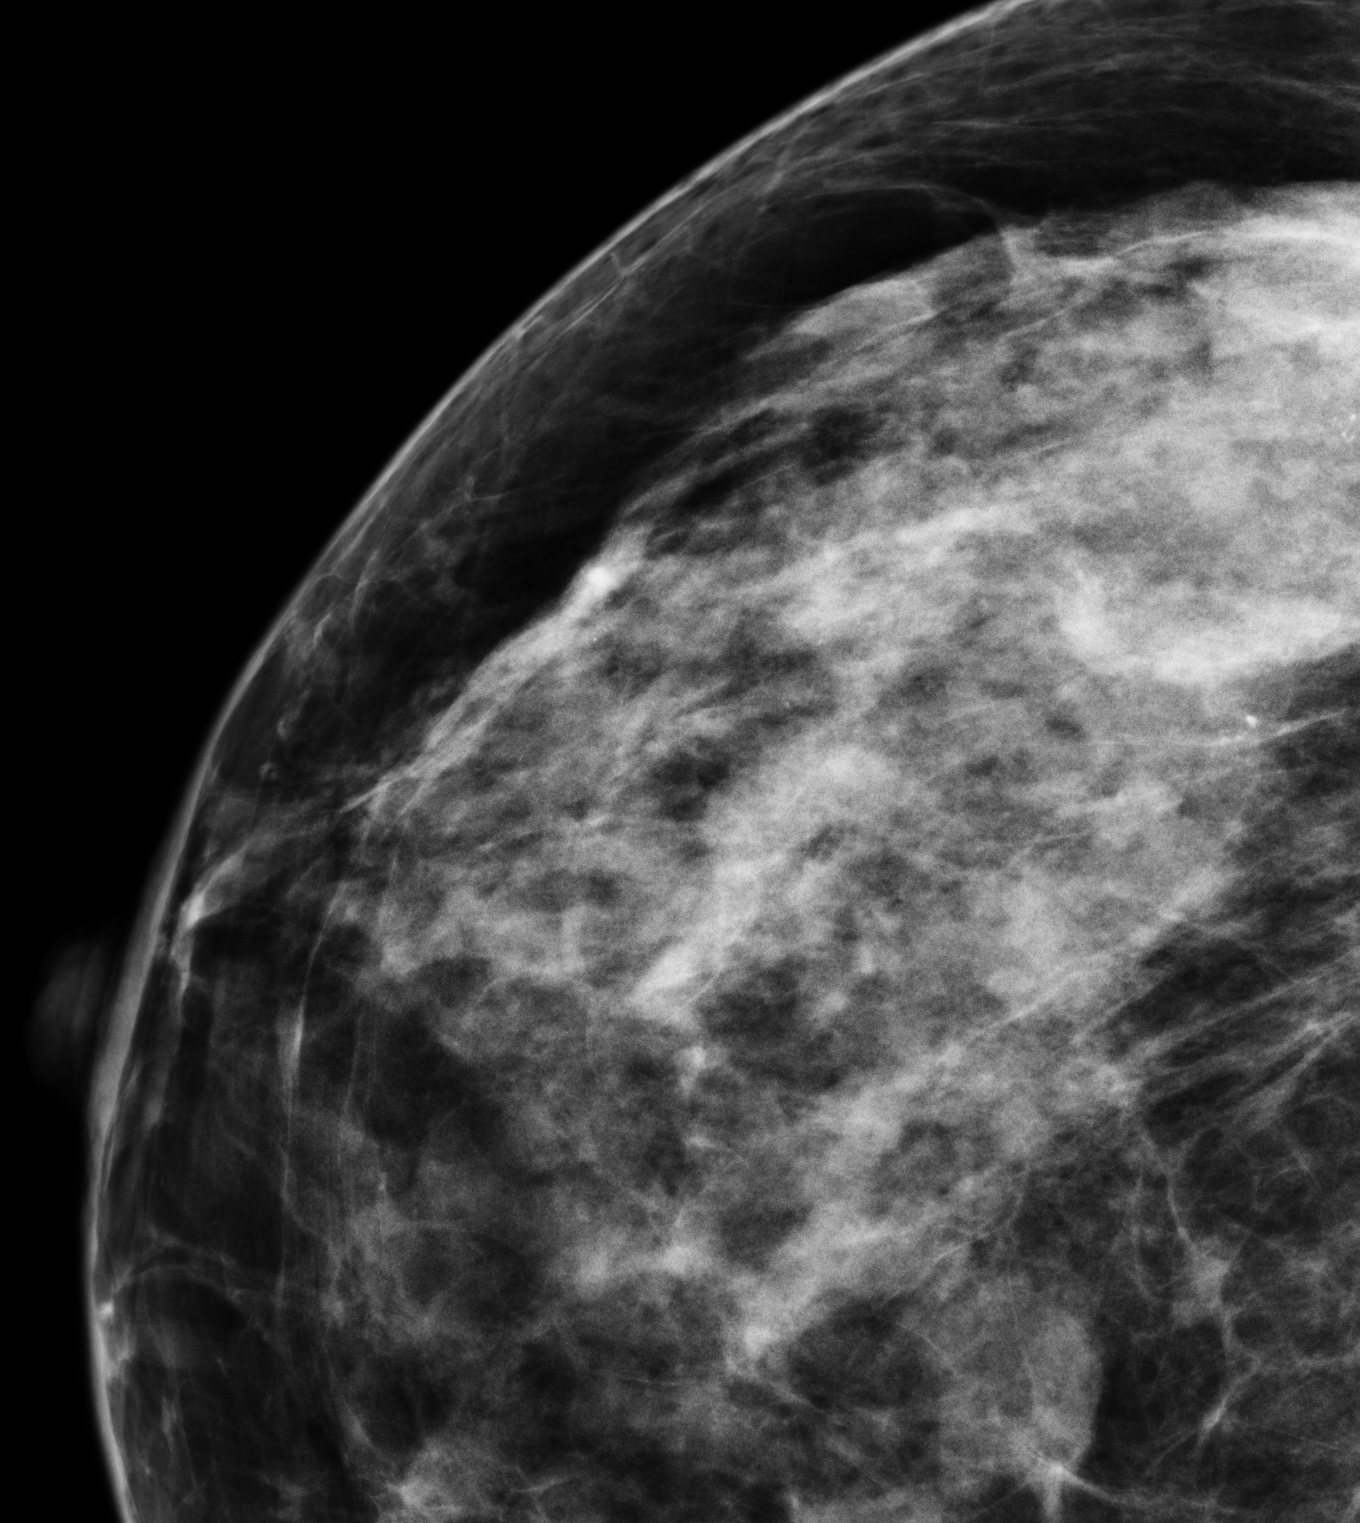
Close-up crop from a mammogram.
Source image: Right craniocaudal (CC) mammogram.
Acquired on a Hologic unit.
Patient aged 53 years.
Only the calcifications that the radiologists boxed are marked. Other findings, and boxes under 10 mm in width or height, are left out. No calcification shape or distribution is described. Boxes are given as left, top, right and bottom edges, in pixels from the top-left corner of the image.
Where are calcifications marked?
The radiologists marked calcifications: {"left": 1188, "top": 364, "right": 1360, "bottom": 824}.